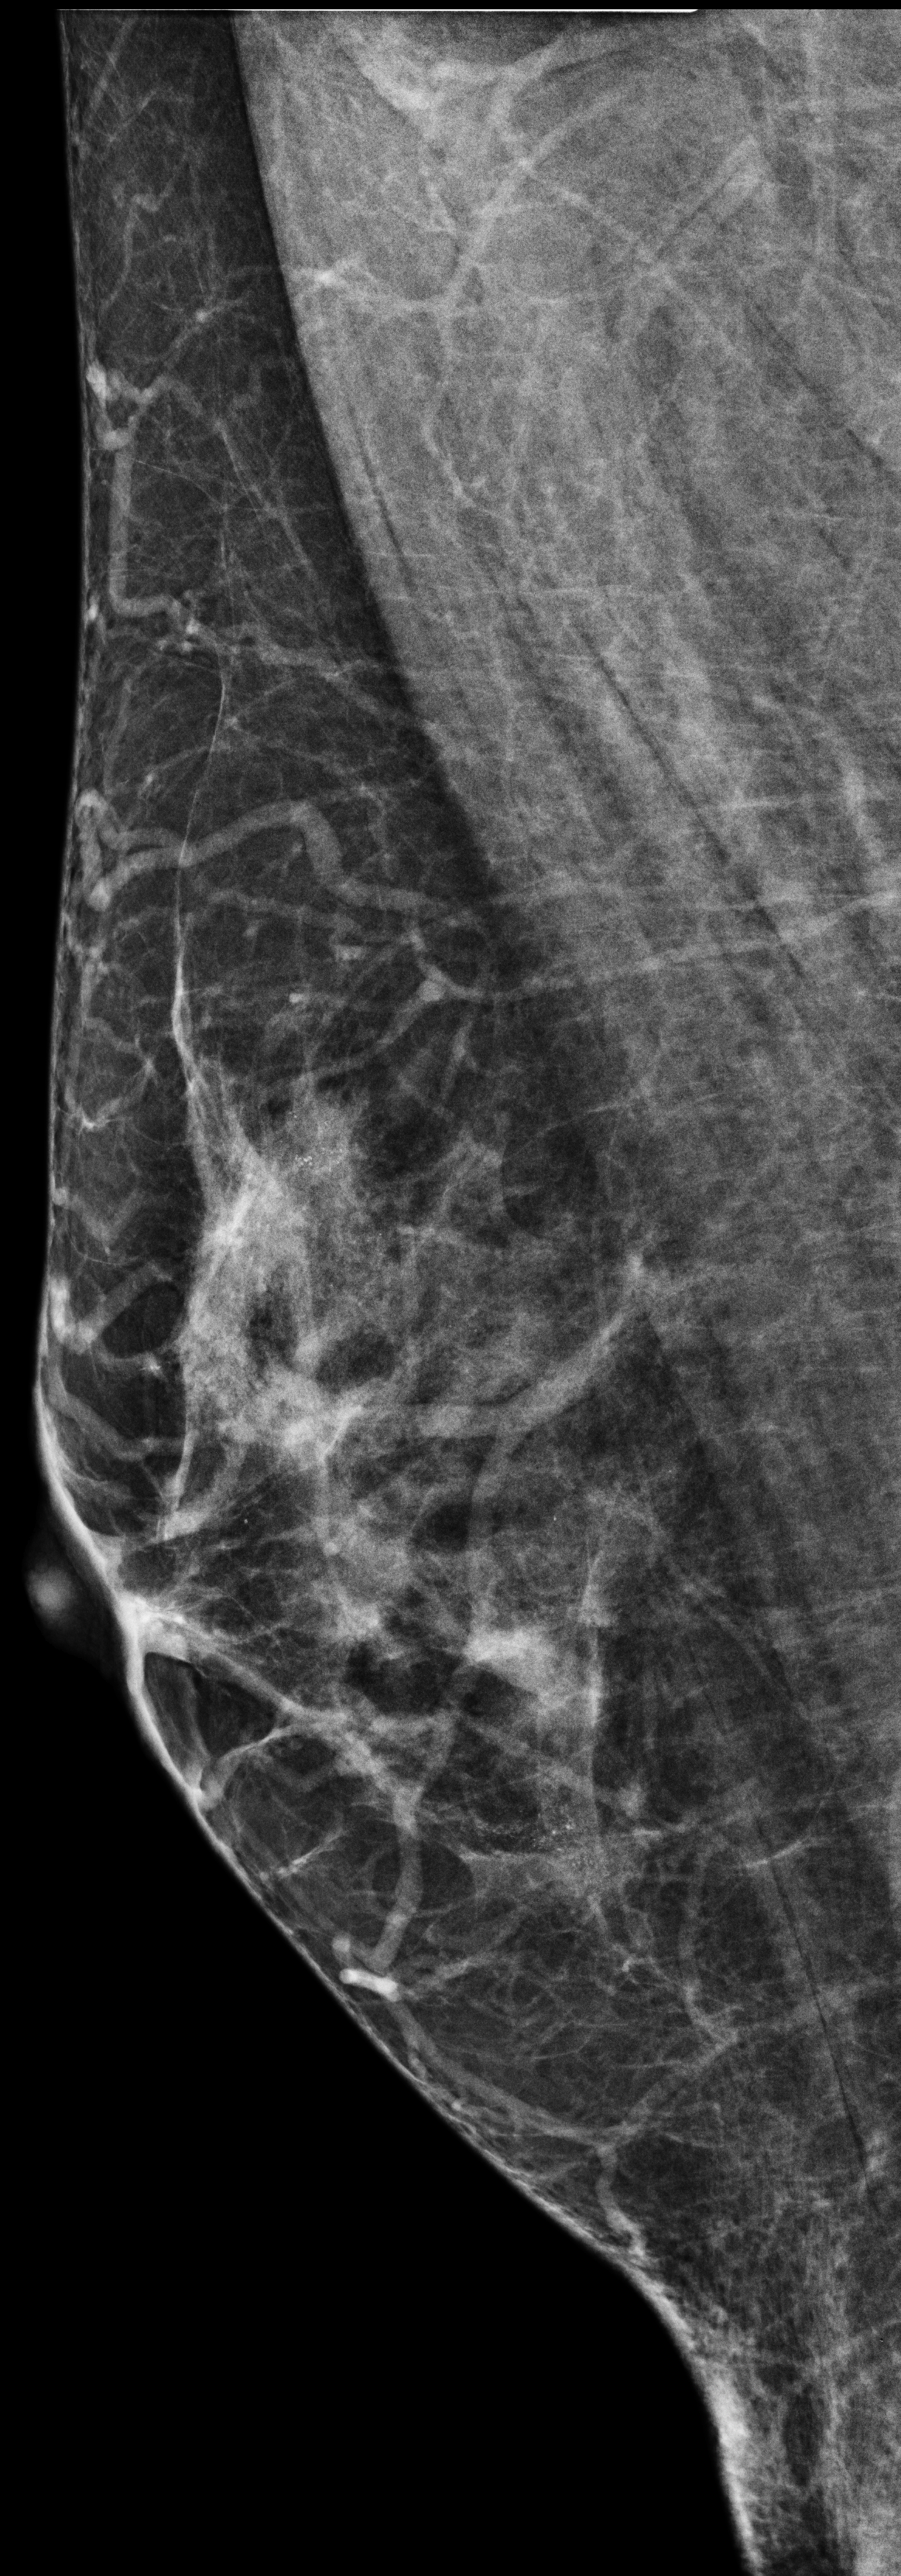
Mediolateral oblique view, right breast, digital mammogram.
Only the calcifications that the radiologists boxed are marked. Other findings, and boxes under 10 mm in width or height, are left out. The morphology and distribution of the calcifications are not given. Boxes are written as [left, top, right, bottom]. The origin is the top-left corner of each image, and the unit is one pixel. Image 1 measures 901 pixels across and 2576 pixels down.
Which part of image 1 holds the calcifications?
Microcalcifications are marked in image 1 (two boxes): [258, 1082, 381, 1216] and [517, 1793, 639, 1925].
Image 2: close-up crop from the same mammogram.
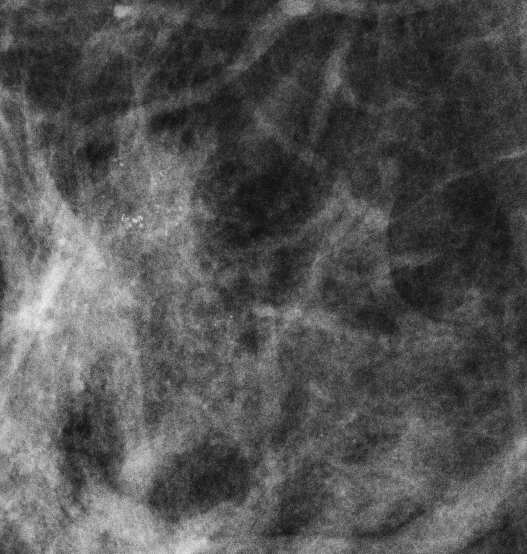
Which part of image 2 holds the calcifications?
In image 2, the box around the marked calcifications lies at [73, 120, 232, 293].
Image 2 contains the first of the boxes listed for image 1.
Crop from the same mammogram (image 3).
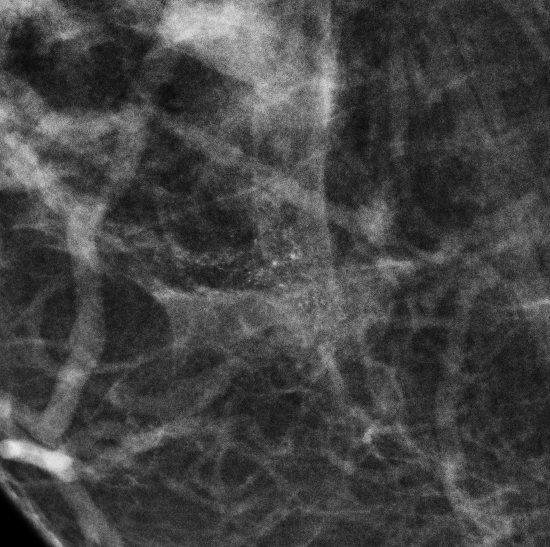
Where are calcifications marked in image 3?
Marked in image 3: microcalcifications, at [227, 213, 385, 383].
Image 3 contains the second of the boxes listed for image 1.